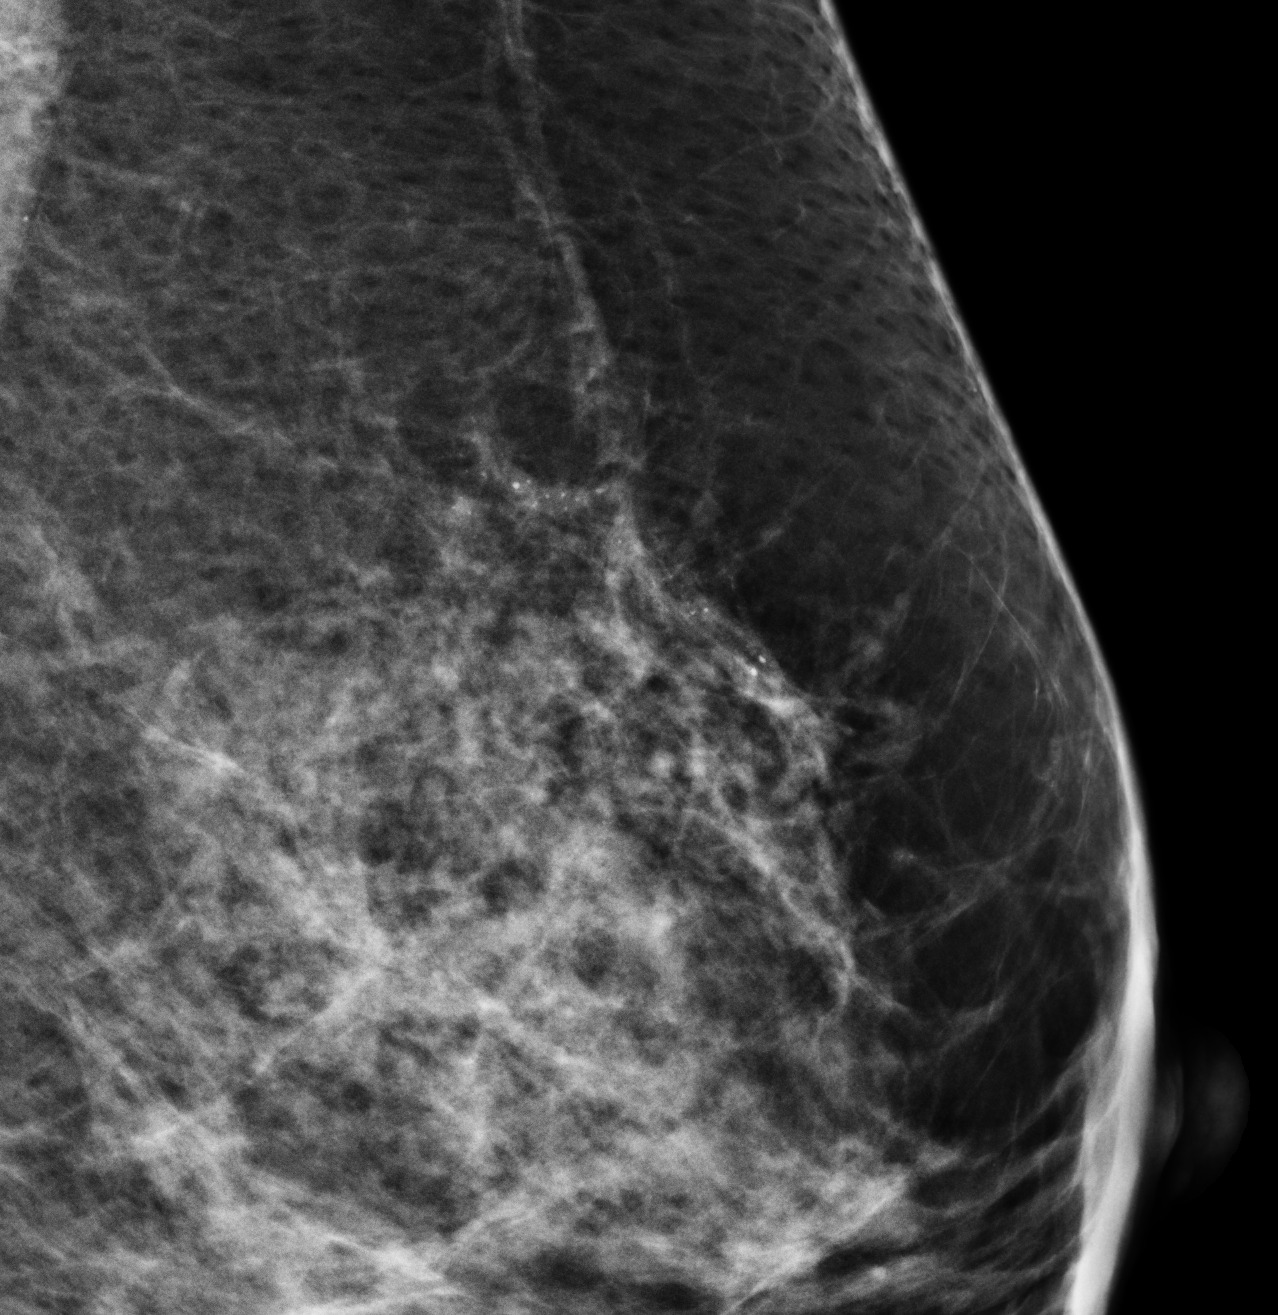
Part of a mammogram, cropped from the full view.
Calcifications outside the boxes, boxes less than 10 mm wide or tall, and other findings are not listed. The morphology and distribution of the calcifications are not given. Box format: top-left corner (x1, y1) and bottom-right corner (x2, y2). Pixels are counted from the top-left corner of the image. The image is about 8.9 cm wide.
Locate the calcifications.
The radiologists marked calcifications: {"x1": 436, "y1": 407, "x2": 814, "y2": 723}.
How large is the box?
The box measures about 26 x 22 mm (width x height).